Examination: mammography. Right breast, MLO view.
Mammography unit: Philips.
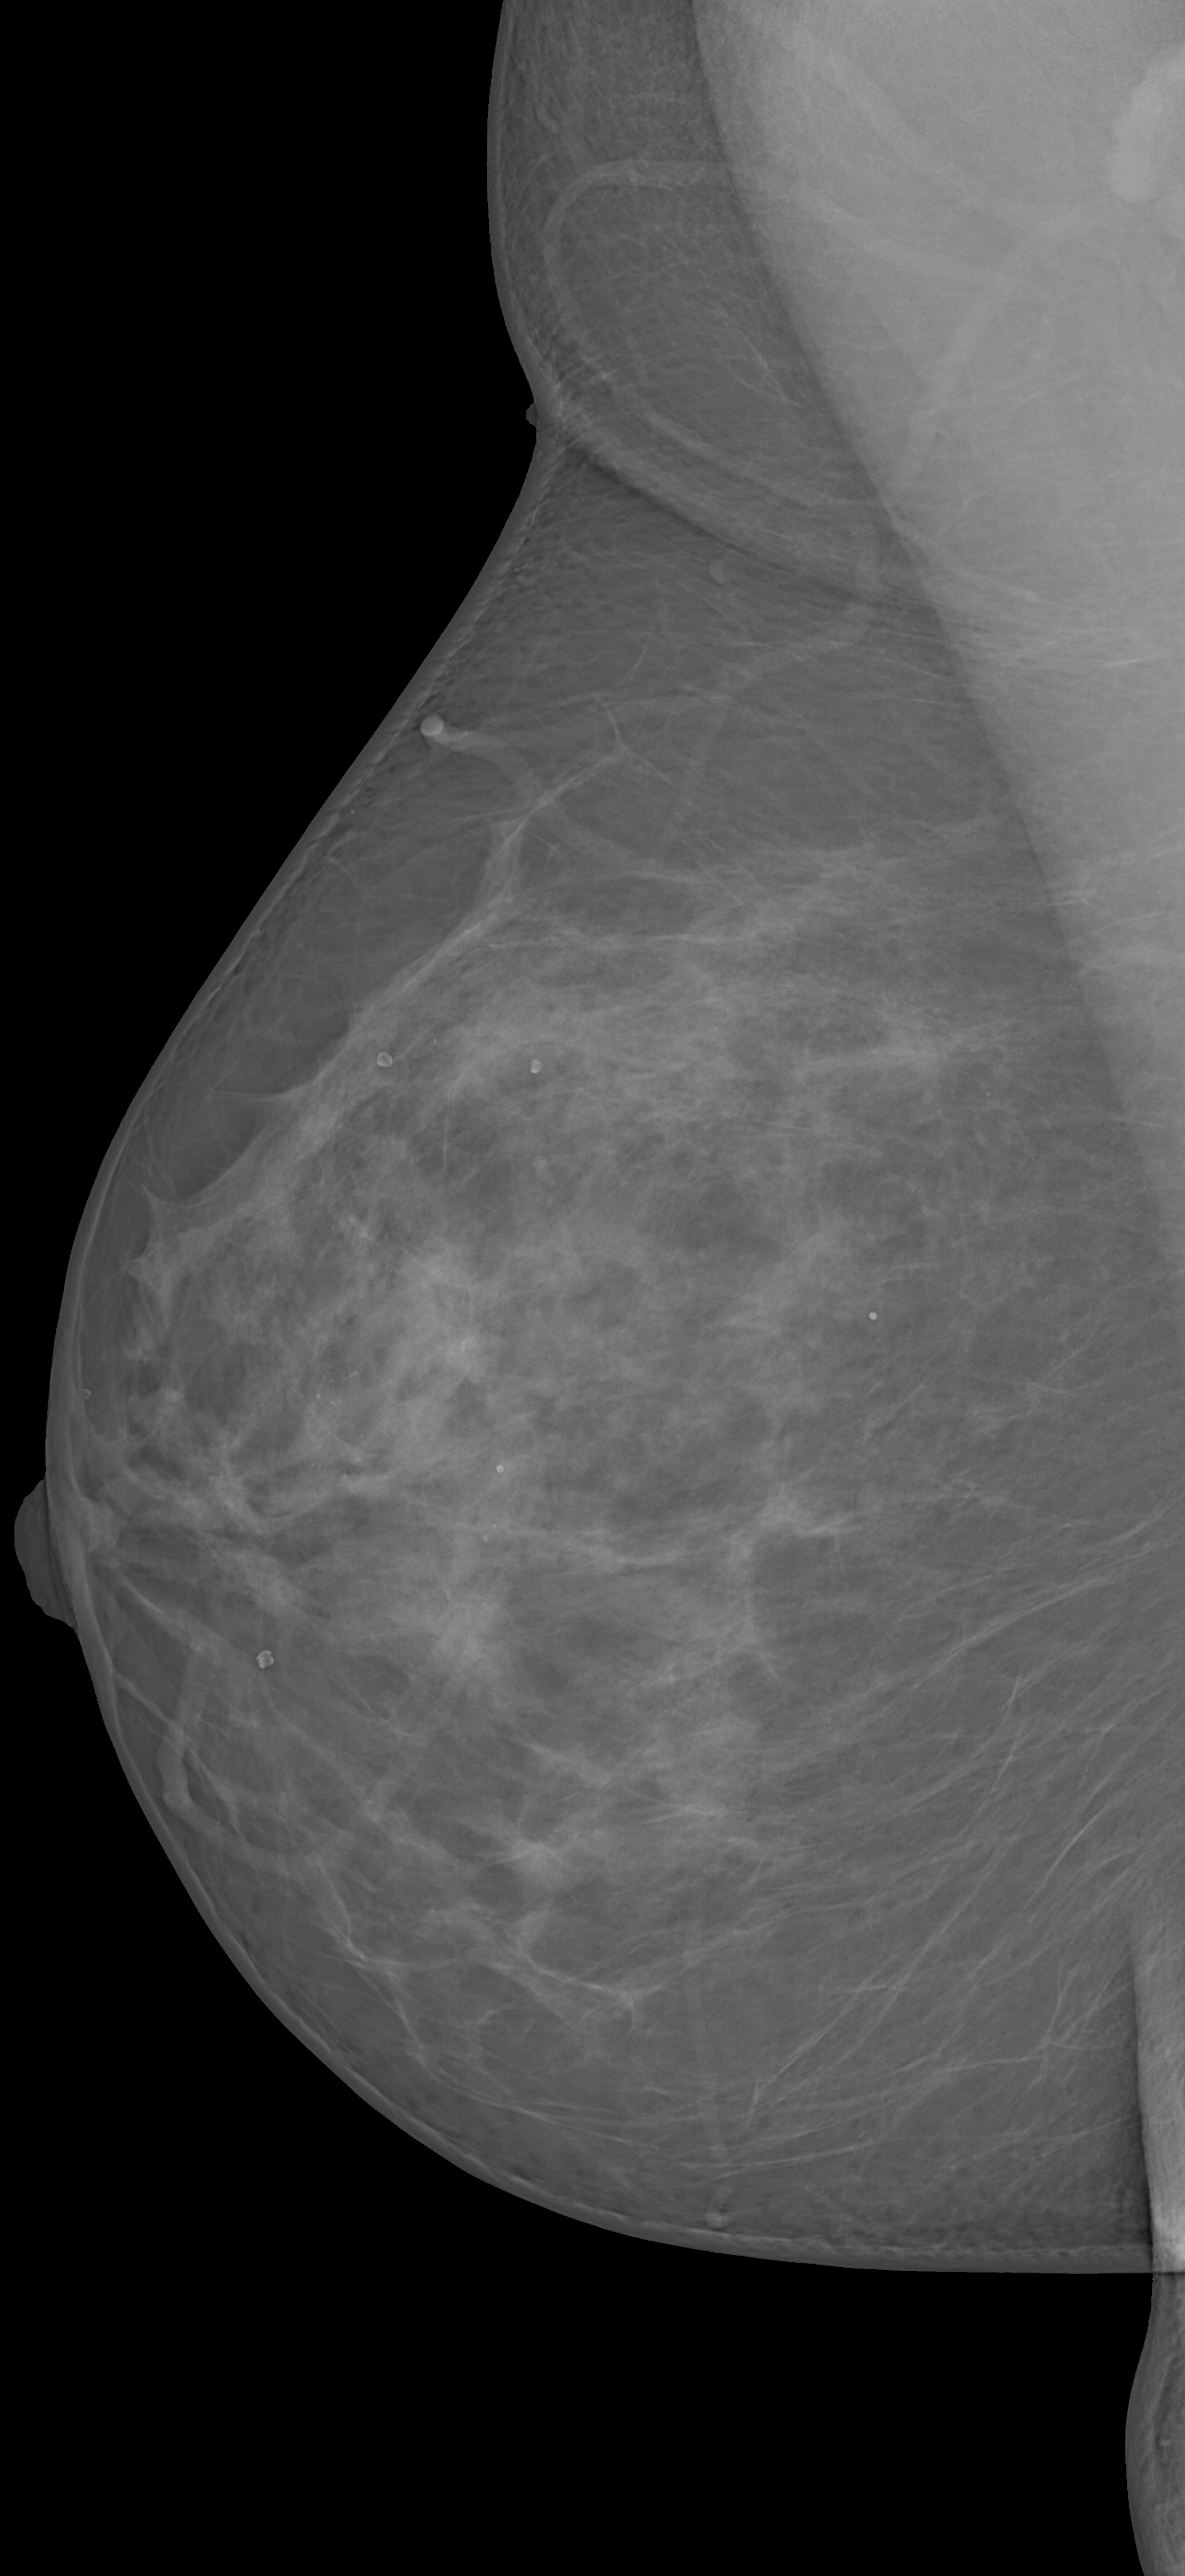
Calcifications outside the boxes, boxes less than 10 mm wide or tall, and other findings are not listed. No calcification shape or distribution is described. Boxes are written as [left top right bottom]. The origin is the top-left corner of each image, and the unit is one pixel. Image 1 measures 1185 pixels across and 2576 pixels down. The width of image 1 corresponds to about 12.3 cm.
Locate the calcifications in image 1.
In image 1, one box marks microcalcifications, at [272 1362 389 1494].
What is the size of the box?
The box measures about 12 x 14 mm (width x height).
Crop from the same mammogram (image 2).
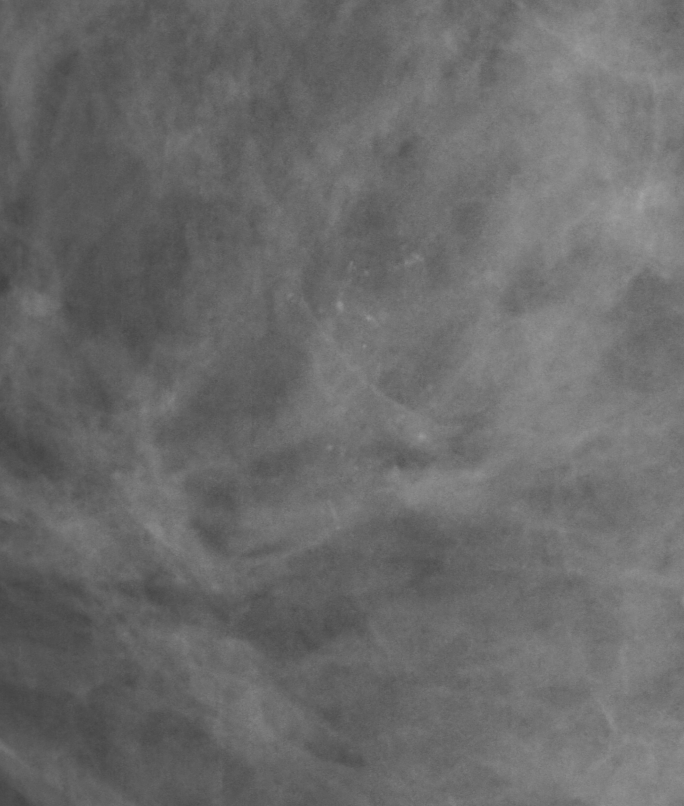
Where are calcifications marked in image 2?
Marked in image 2: microcalcifications, at [243 235 487 509].